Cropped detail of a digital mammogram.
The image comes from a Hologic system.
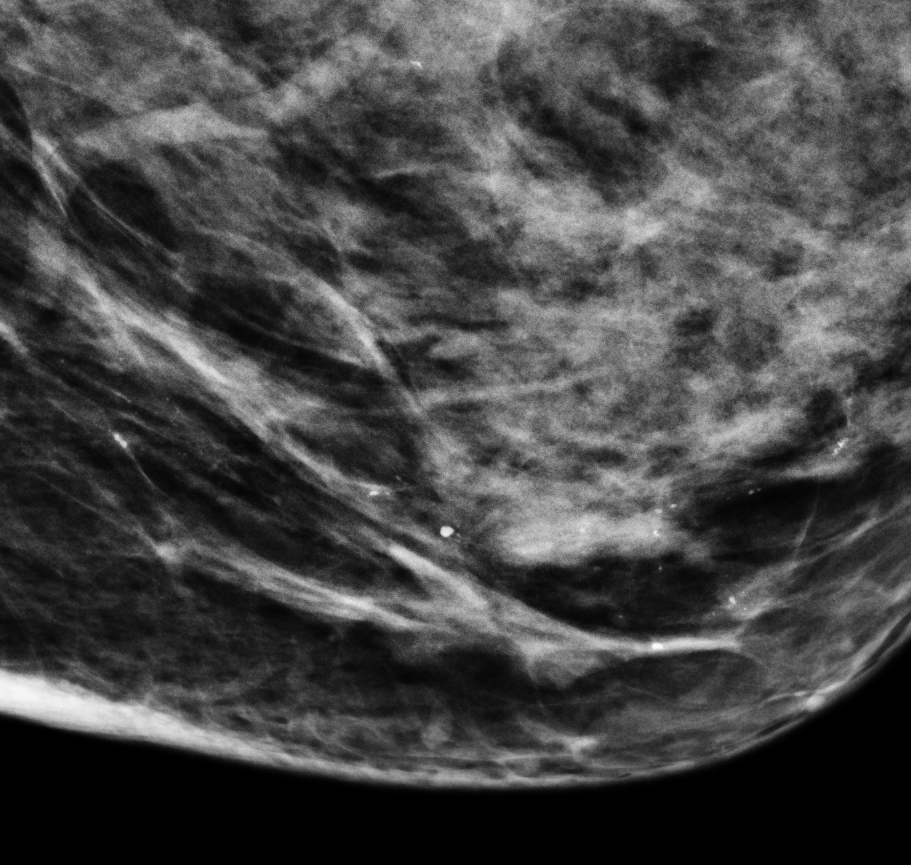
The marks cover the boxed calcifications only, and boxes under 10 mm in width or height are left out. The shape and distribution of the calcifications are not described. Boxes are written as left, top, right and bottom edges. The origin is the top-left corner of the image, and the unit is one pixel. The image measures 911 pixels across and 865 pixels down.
{"finding": "calcifications", "boxes": [{"left": 30, "top": 292, "right": 279, "bottom": 515}, {"left": 529, "top": 435, "right": 867, "bottom": 653}]}